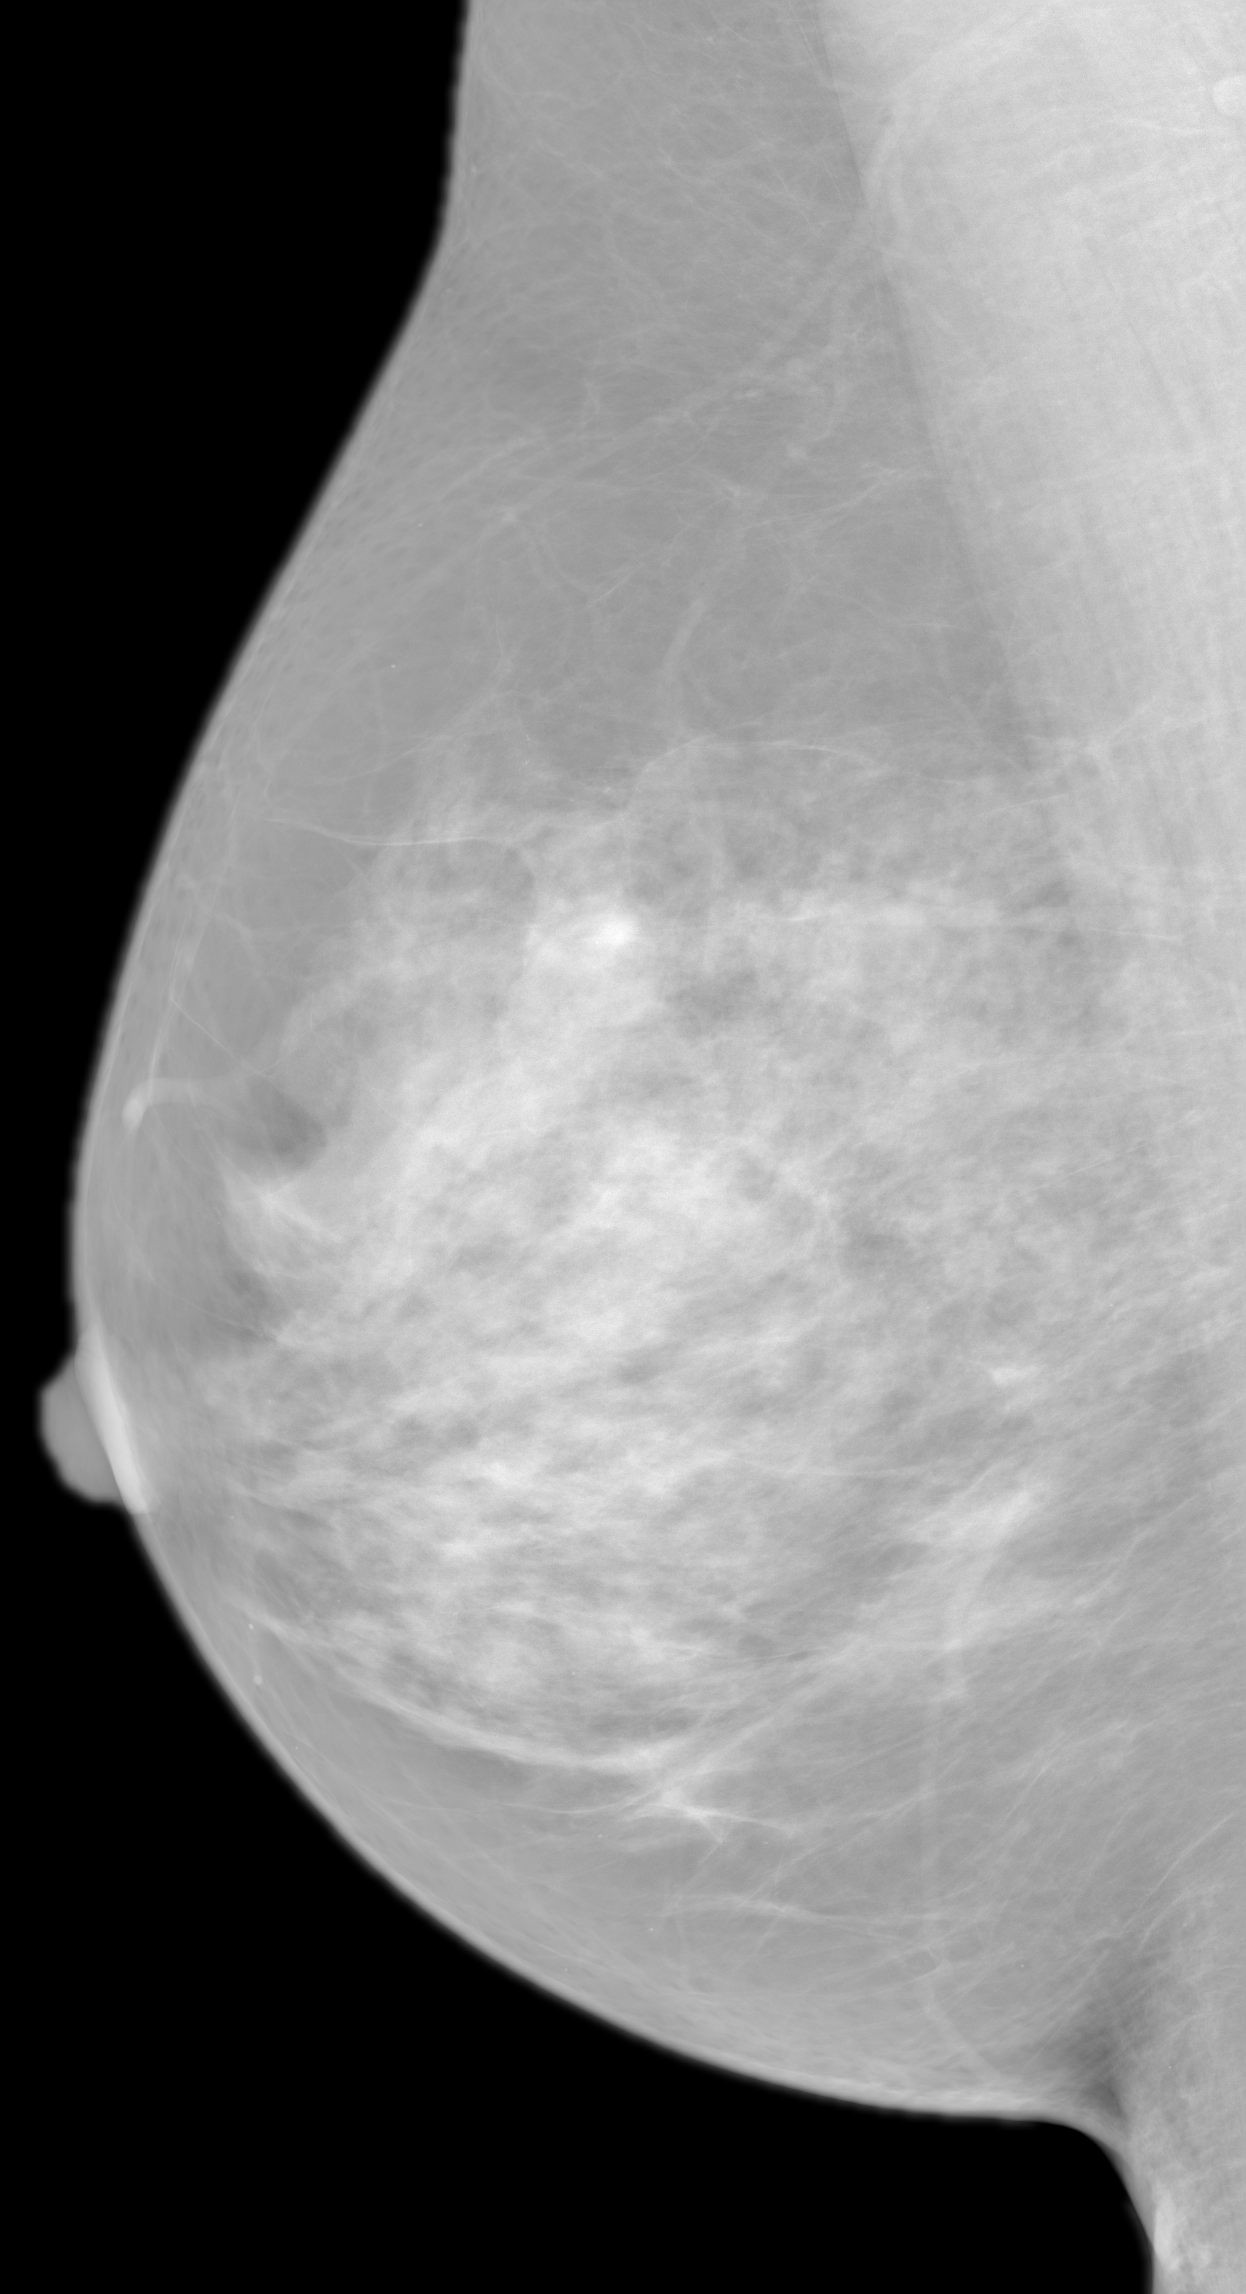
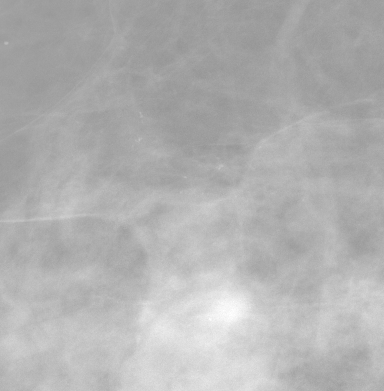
Mammogram of the right breast, mediolateral oblique (MLO) view.
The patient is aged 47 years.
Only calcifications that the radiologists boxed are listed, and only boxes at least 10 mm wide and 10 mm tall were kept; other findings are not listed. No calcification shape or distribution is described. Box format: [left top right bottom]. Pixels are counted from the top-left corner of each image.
The radiologists marked calcifications in image 1: [493 717 695 853].
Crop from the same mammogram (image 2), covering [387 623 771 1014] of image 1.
In image 2, one box marks calcifications, at [106 94 308 230].